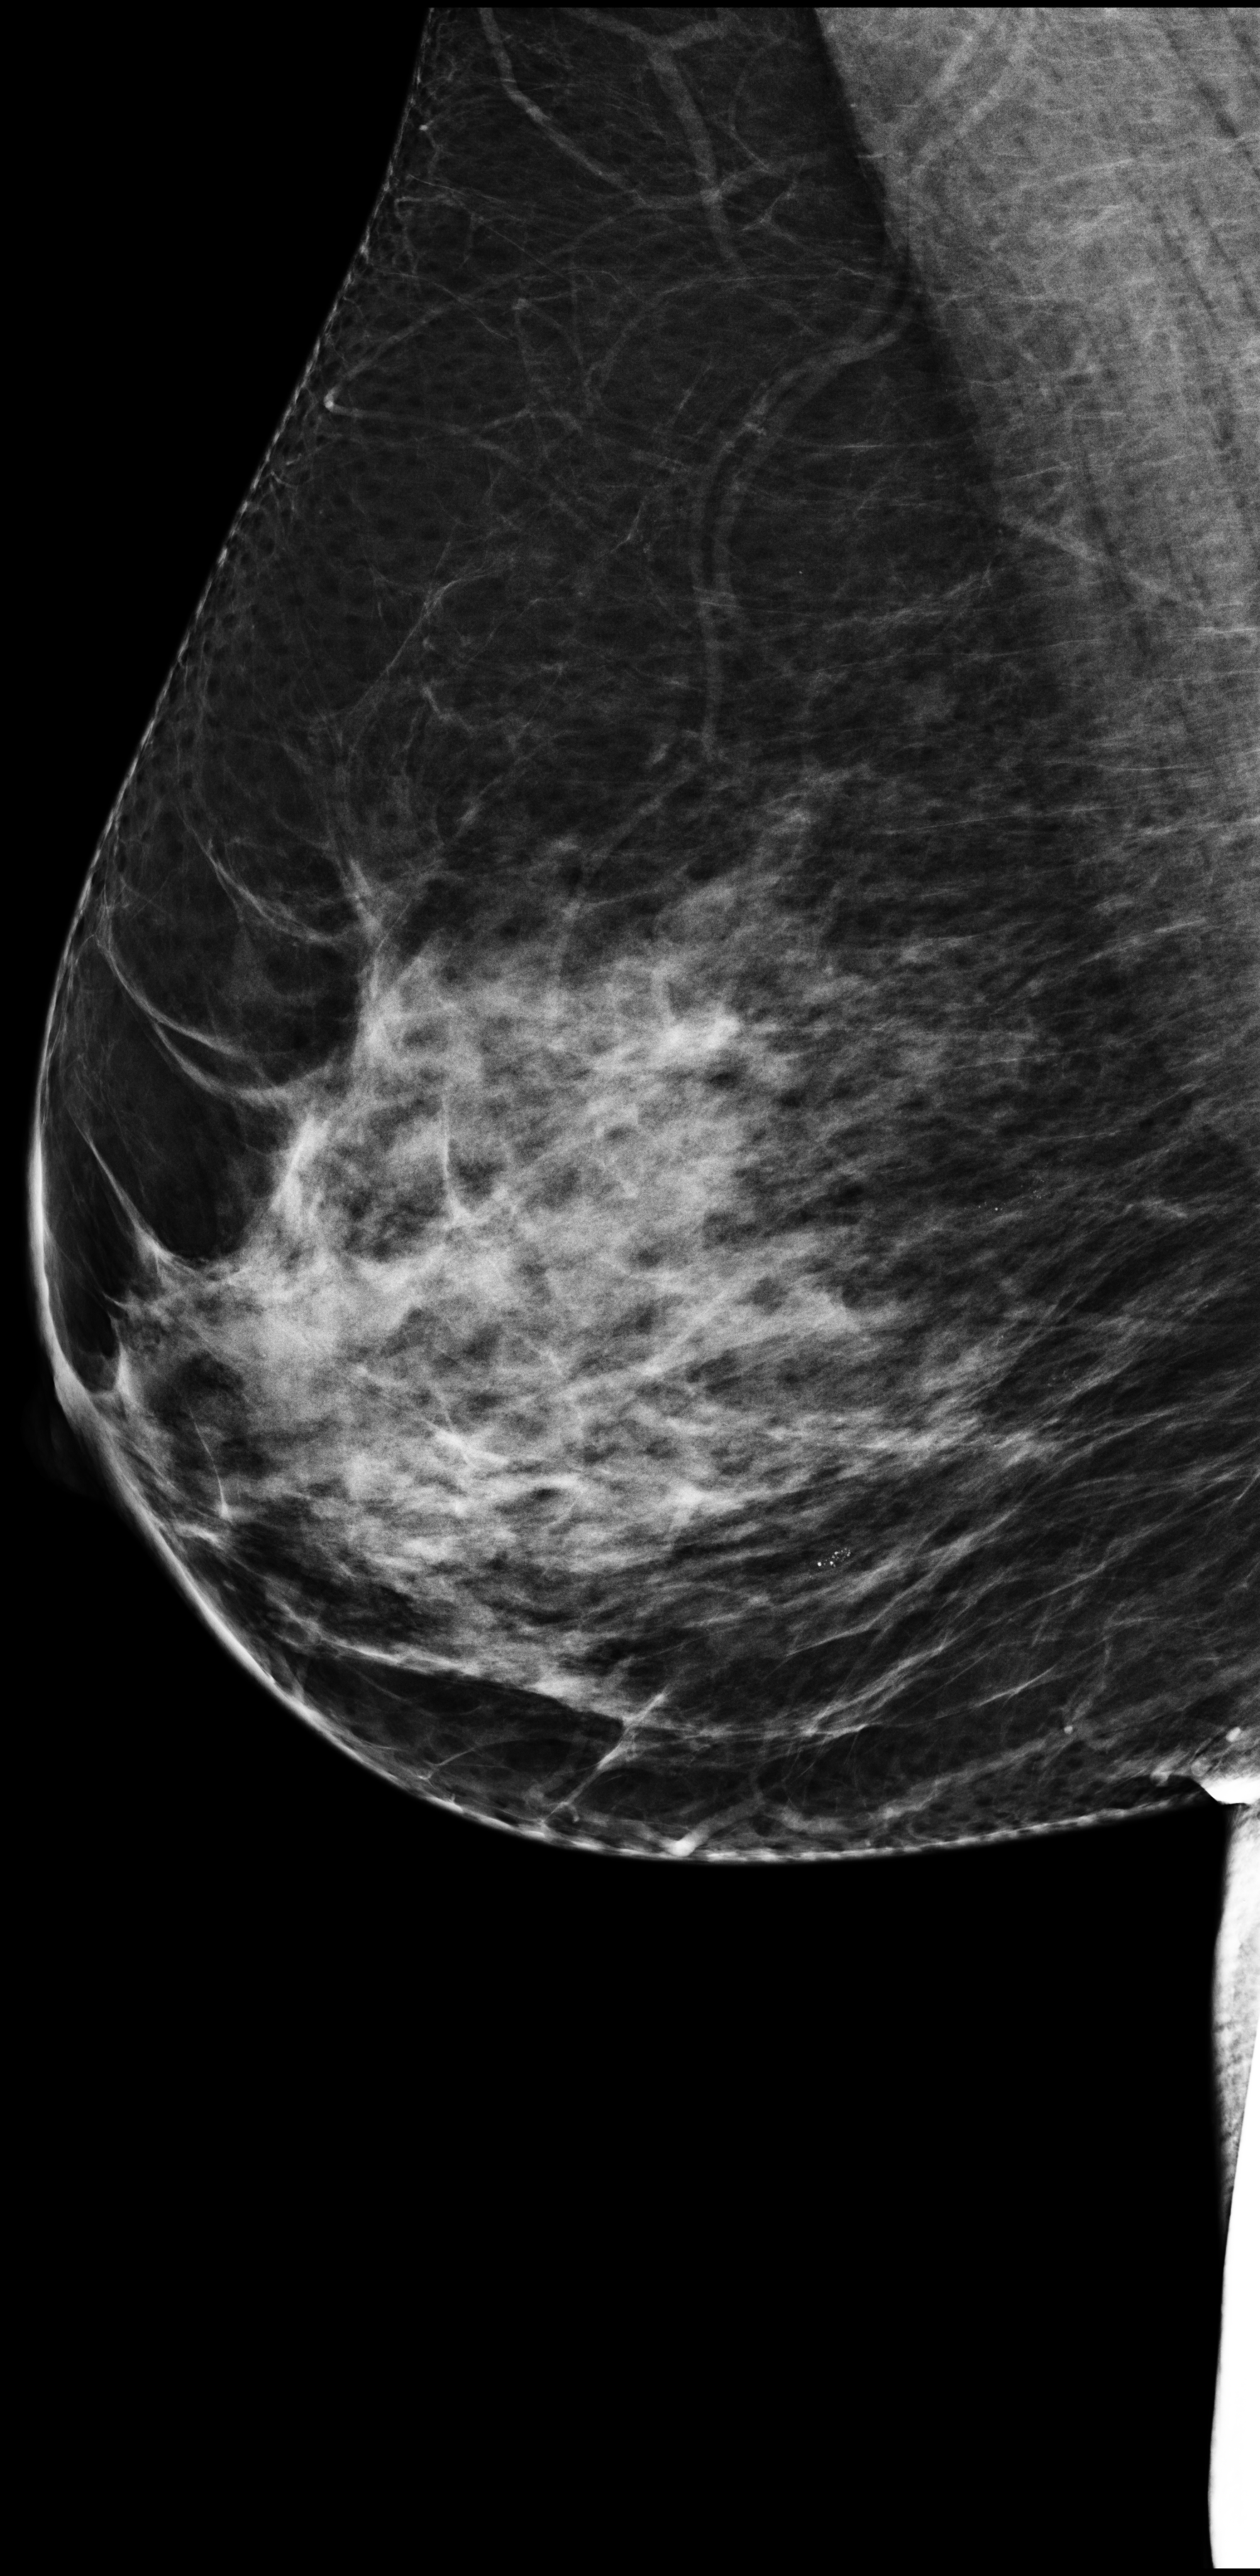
Examination: mammography. Right breast, MLO view.
The image comes from a Hologic system.
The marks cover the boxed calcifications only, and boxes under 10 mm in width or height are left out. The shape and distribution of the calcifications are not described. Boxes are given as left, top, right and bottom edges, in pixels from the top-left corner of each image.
{"image": 1, "finding": "microcalcifications", "boxes": [{"left": 708, "top": 1490, "right": 954, "bottom": 1638}, {"left": 870, "top": 1138, "right": 1129, "bottom": 1275}]}
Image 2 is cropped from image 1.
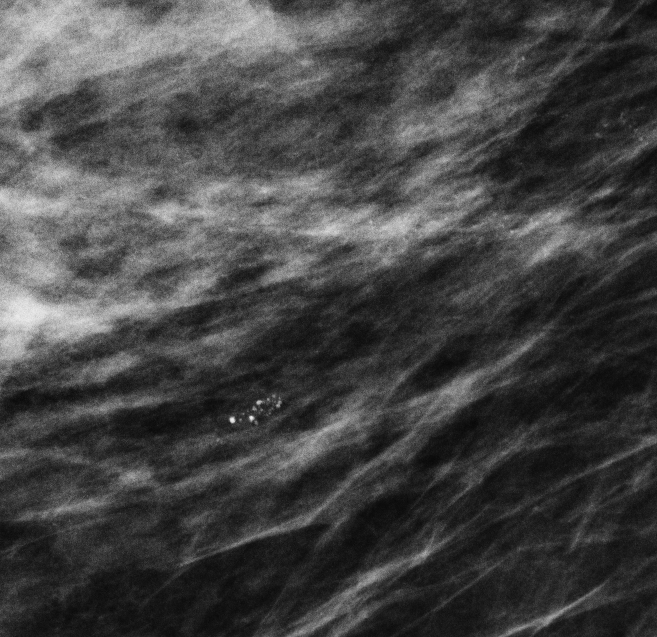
{"image": 2, "finding": "microcalcifications", "boxes": [{"left": 55, "top": 302, "right": 447, "bottom": 538}]}
{"image": 2, "shows_boxes_of_image_1": "first"}
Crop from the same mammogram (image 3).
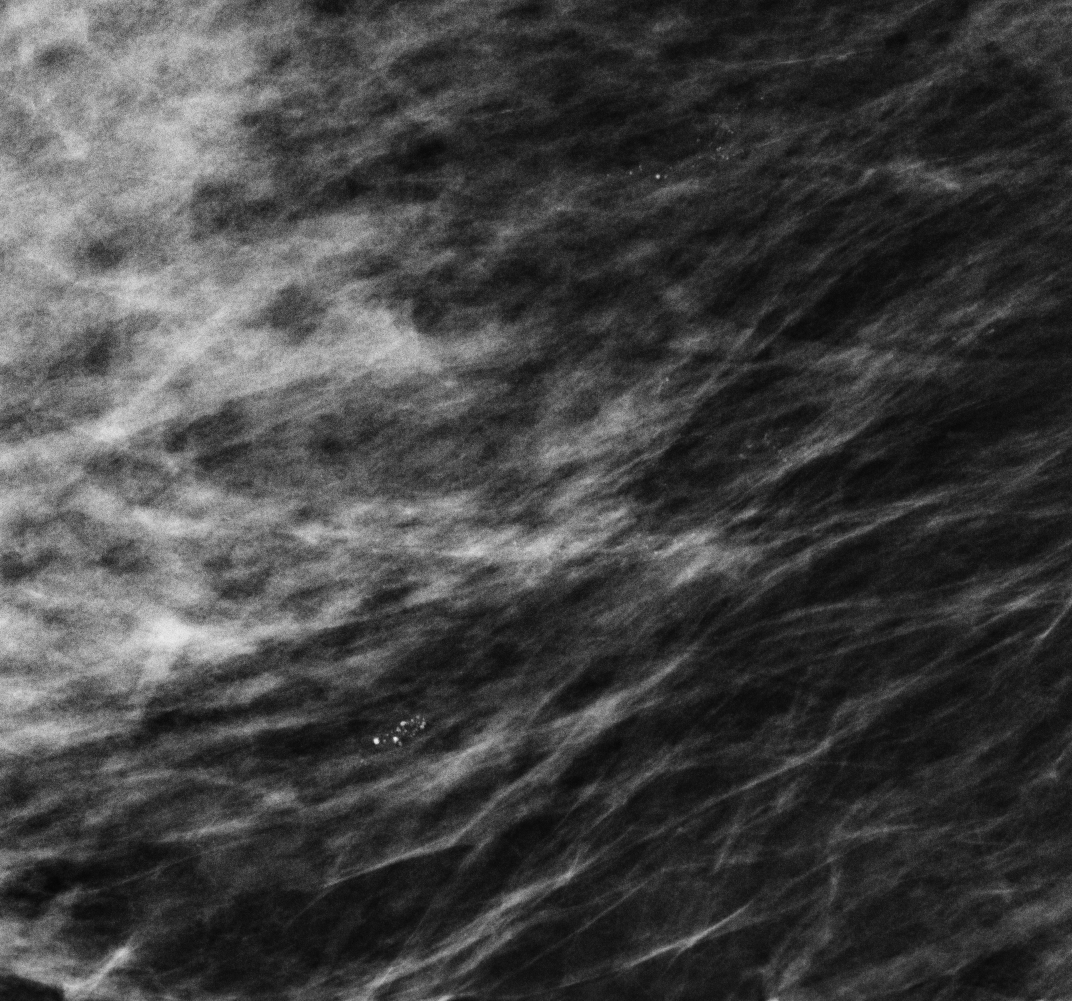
{"image": 3, "finding": "microcalcifications", "boxes": [{"left": 199, "top": 623, "right": 591, "bottom": 859}, {"left": 457, "top": 63, "right": 868, "bottom": 281}]}